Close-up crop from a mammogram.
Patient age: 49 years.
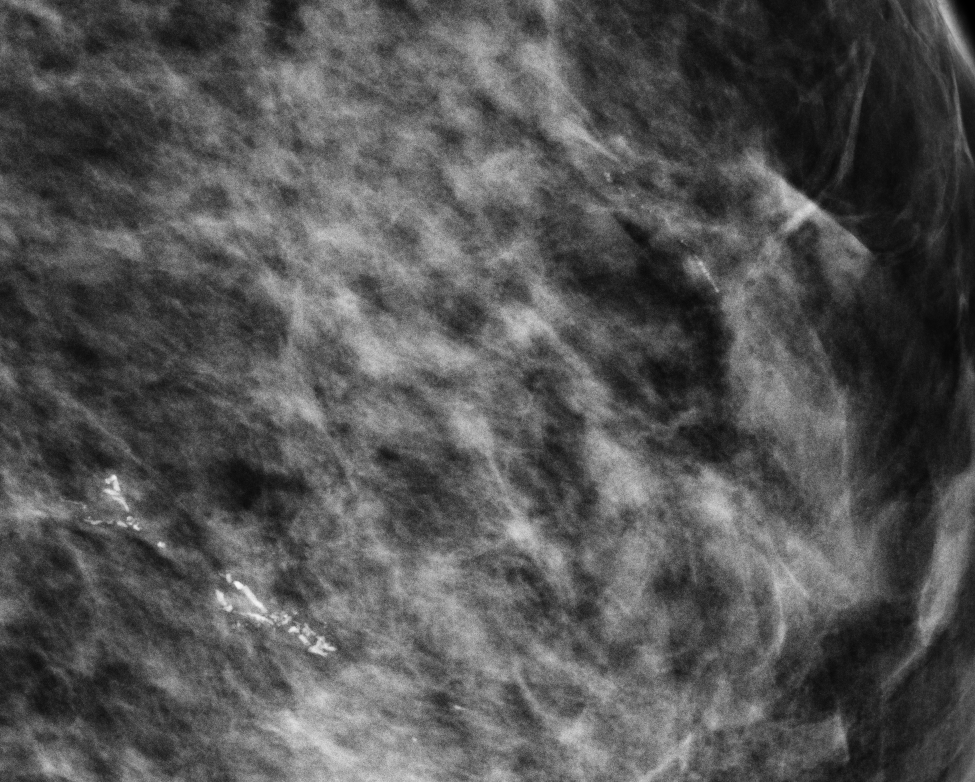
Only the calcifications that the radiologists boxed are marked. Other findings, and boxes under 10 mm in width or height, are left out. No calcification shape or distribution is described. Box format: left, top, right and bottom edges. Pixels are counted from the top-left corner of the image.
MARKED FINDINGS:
Marked: calcifications, at {"left": 66, "top": 466, "right": 356, "bottom": 664} and {"left": 566, "top": 143, "right": 758, "bottom": 296}.